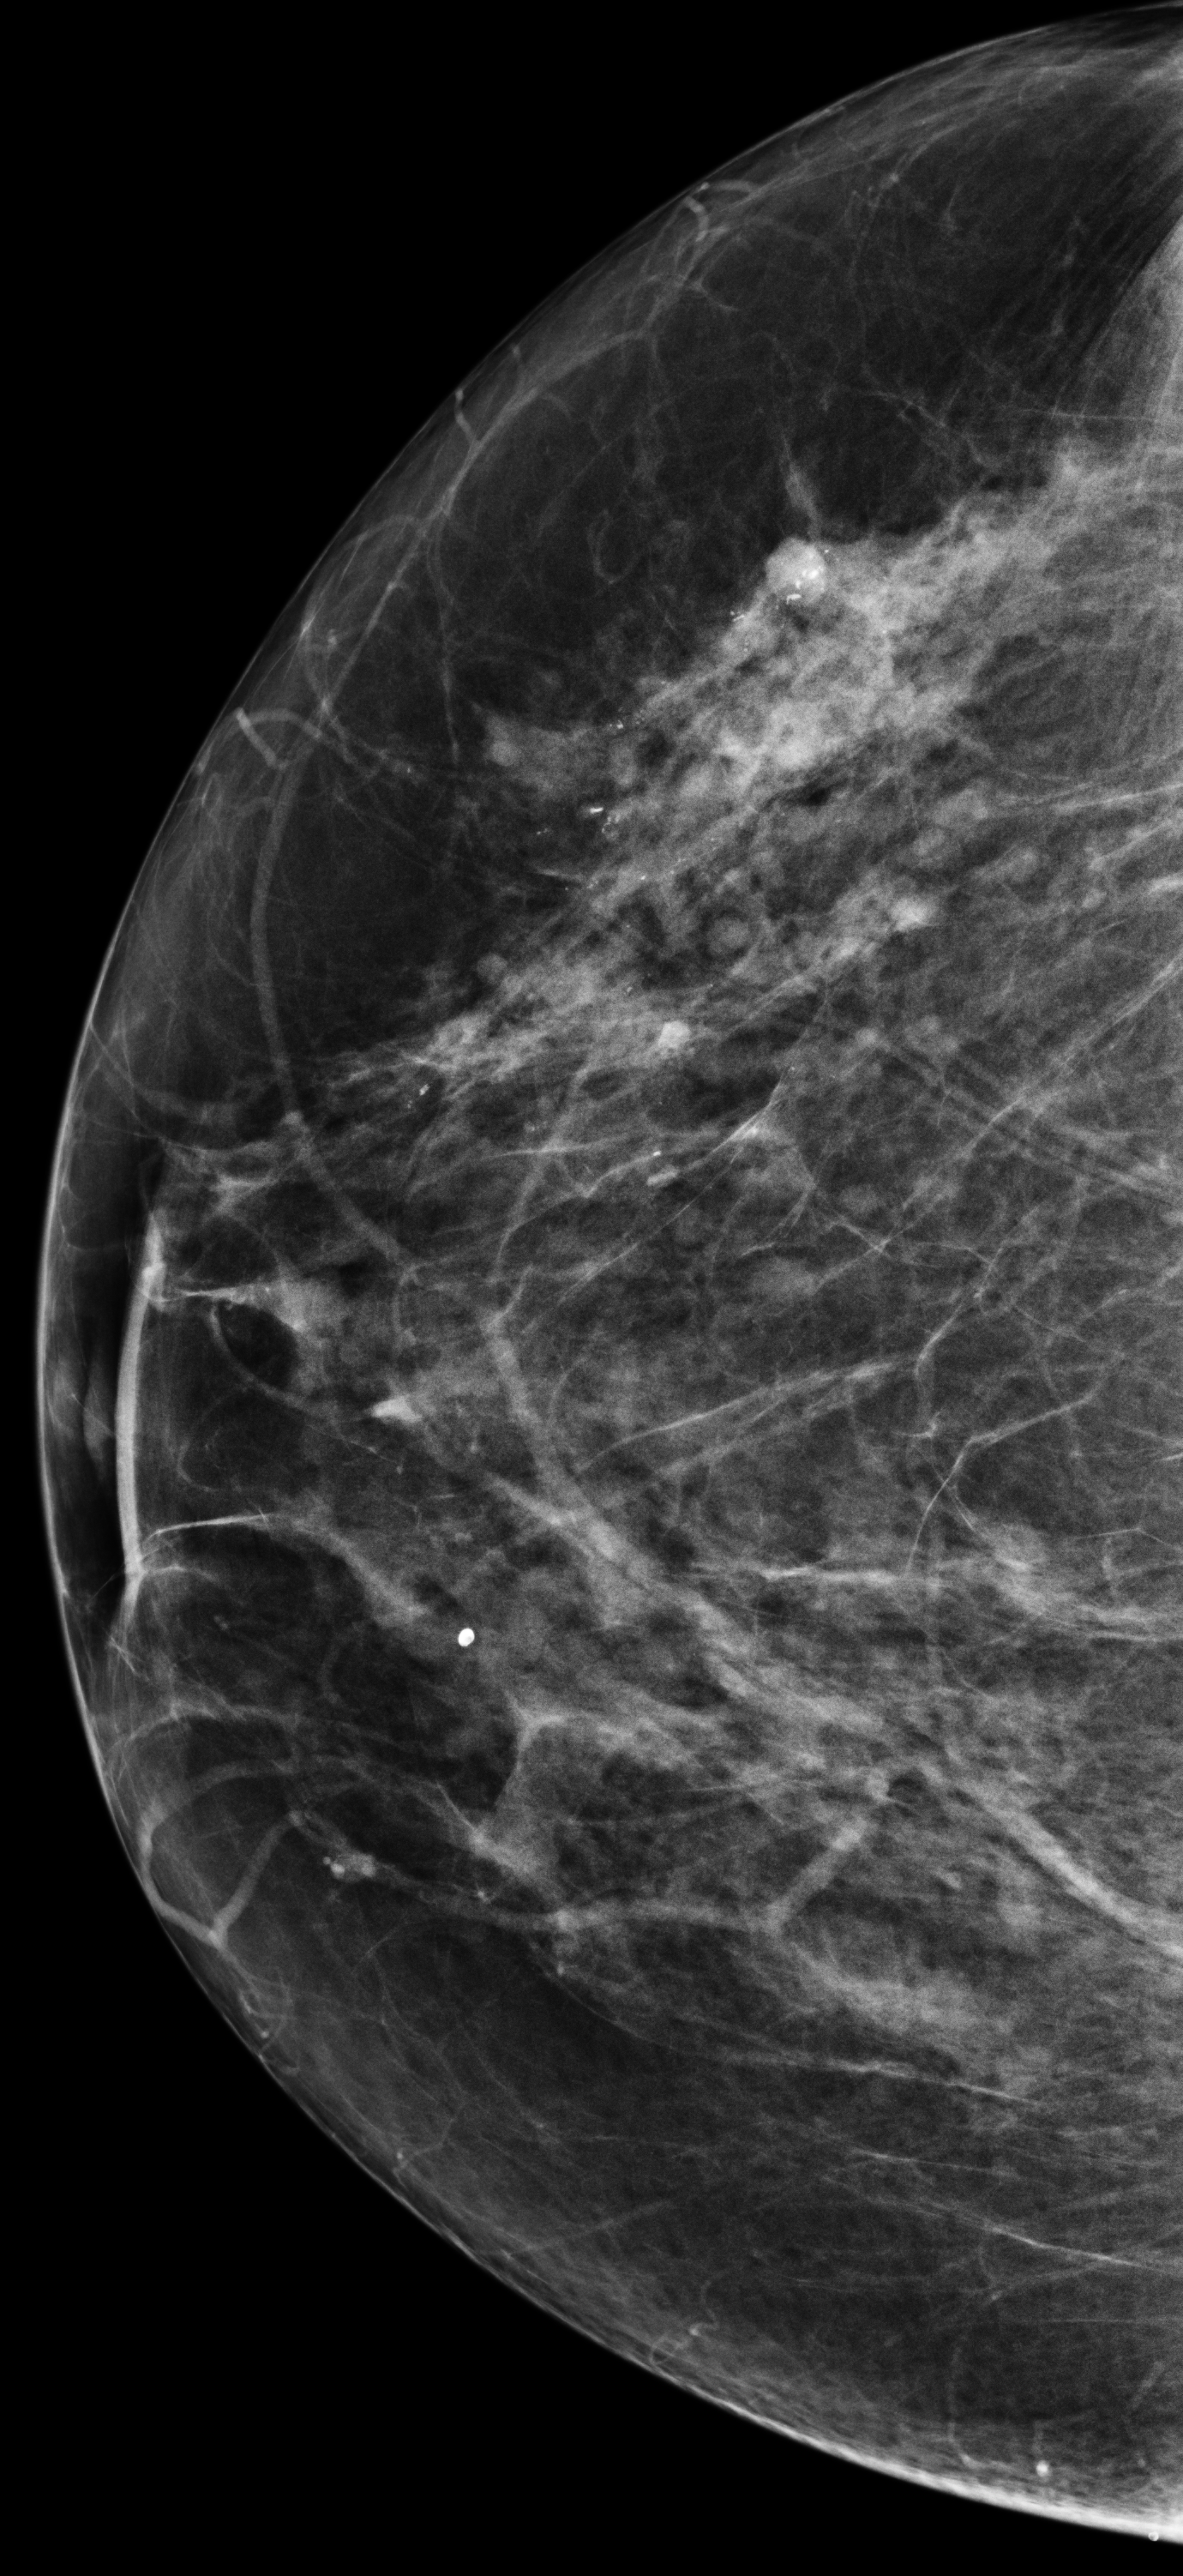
This is the CC view of the right breast.
Mammography unit: Hologic.
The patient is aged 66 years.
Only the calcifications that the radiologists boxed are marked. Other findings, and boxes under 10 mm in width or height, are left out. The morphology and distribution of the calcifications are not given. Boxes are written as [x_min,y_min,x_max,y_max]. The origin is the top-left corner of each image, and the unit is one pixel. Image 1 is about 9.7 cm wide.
Marked calcifications in image 1: [519,765,763,1002]; [682,519,873,676]
Box sizes (width x height): about 20 x 19 mm; 16 x 13 mm
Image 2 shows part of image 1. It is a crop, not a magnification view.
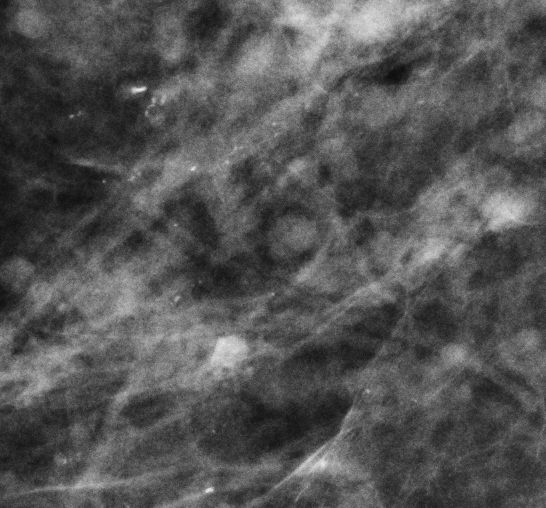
Marked calcifications in image 2: [48,37,333,314]
Image 2 contains the first of the boxes listed for image 1.
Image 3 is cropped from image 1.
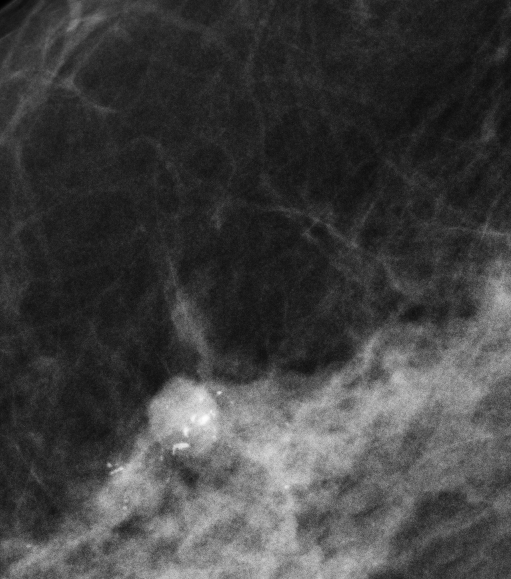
Marked calcifications in image 3: [51,355,273,538]
Image 3 contains the second of the boxes listed for image 1.